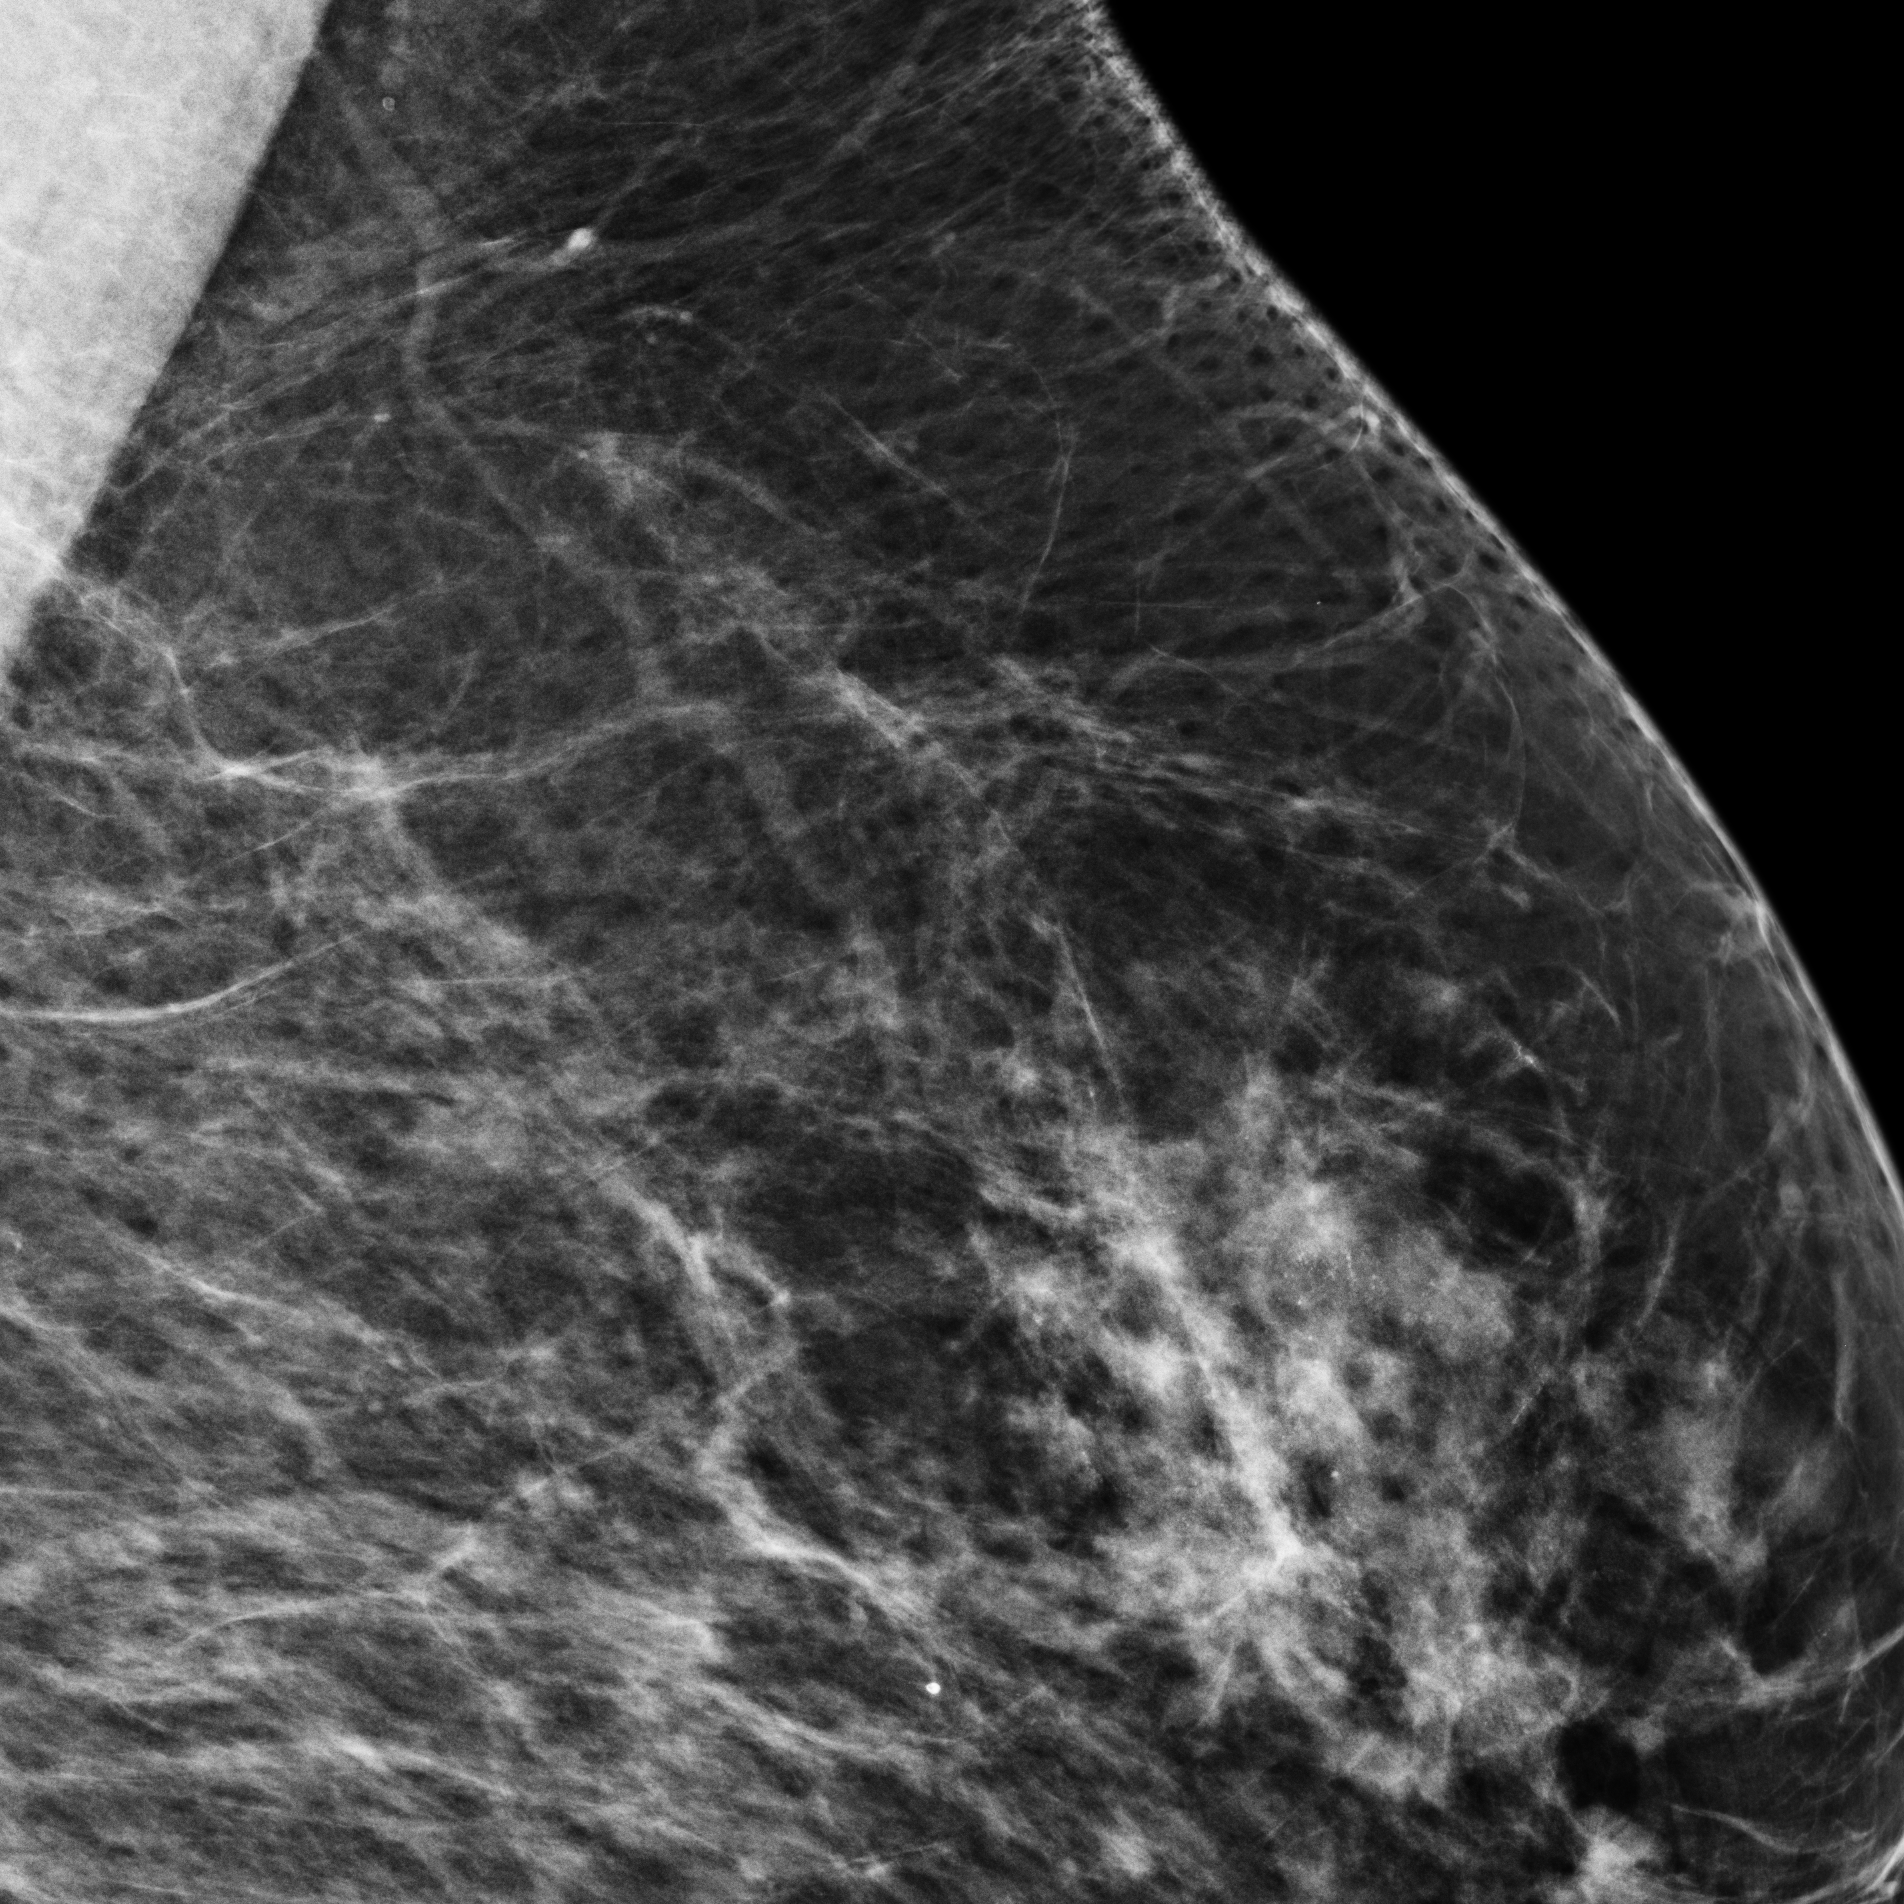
This image is cropped from a mammogram.
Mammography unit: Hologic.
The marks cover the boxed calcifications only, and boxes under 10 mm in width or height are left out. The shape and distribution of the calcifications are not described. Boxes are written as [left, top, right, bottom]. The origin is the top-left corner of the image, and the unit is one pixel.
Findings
Marked: calcifications, at [1034, 1144, 1493, 1671].